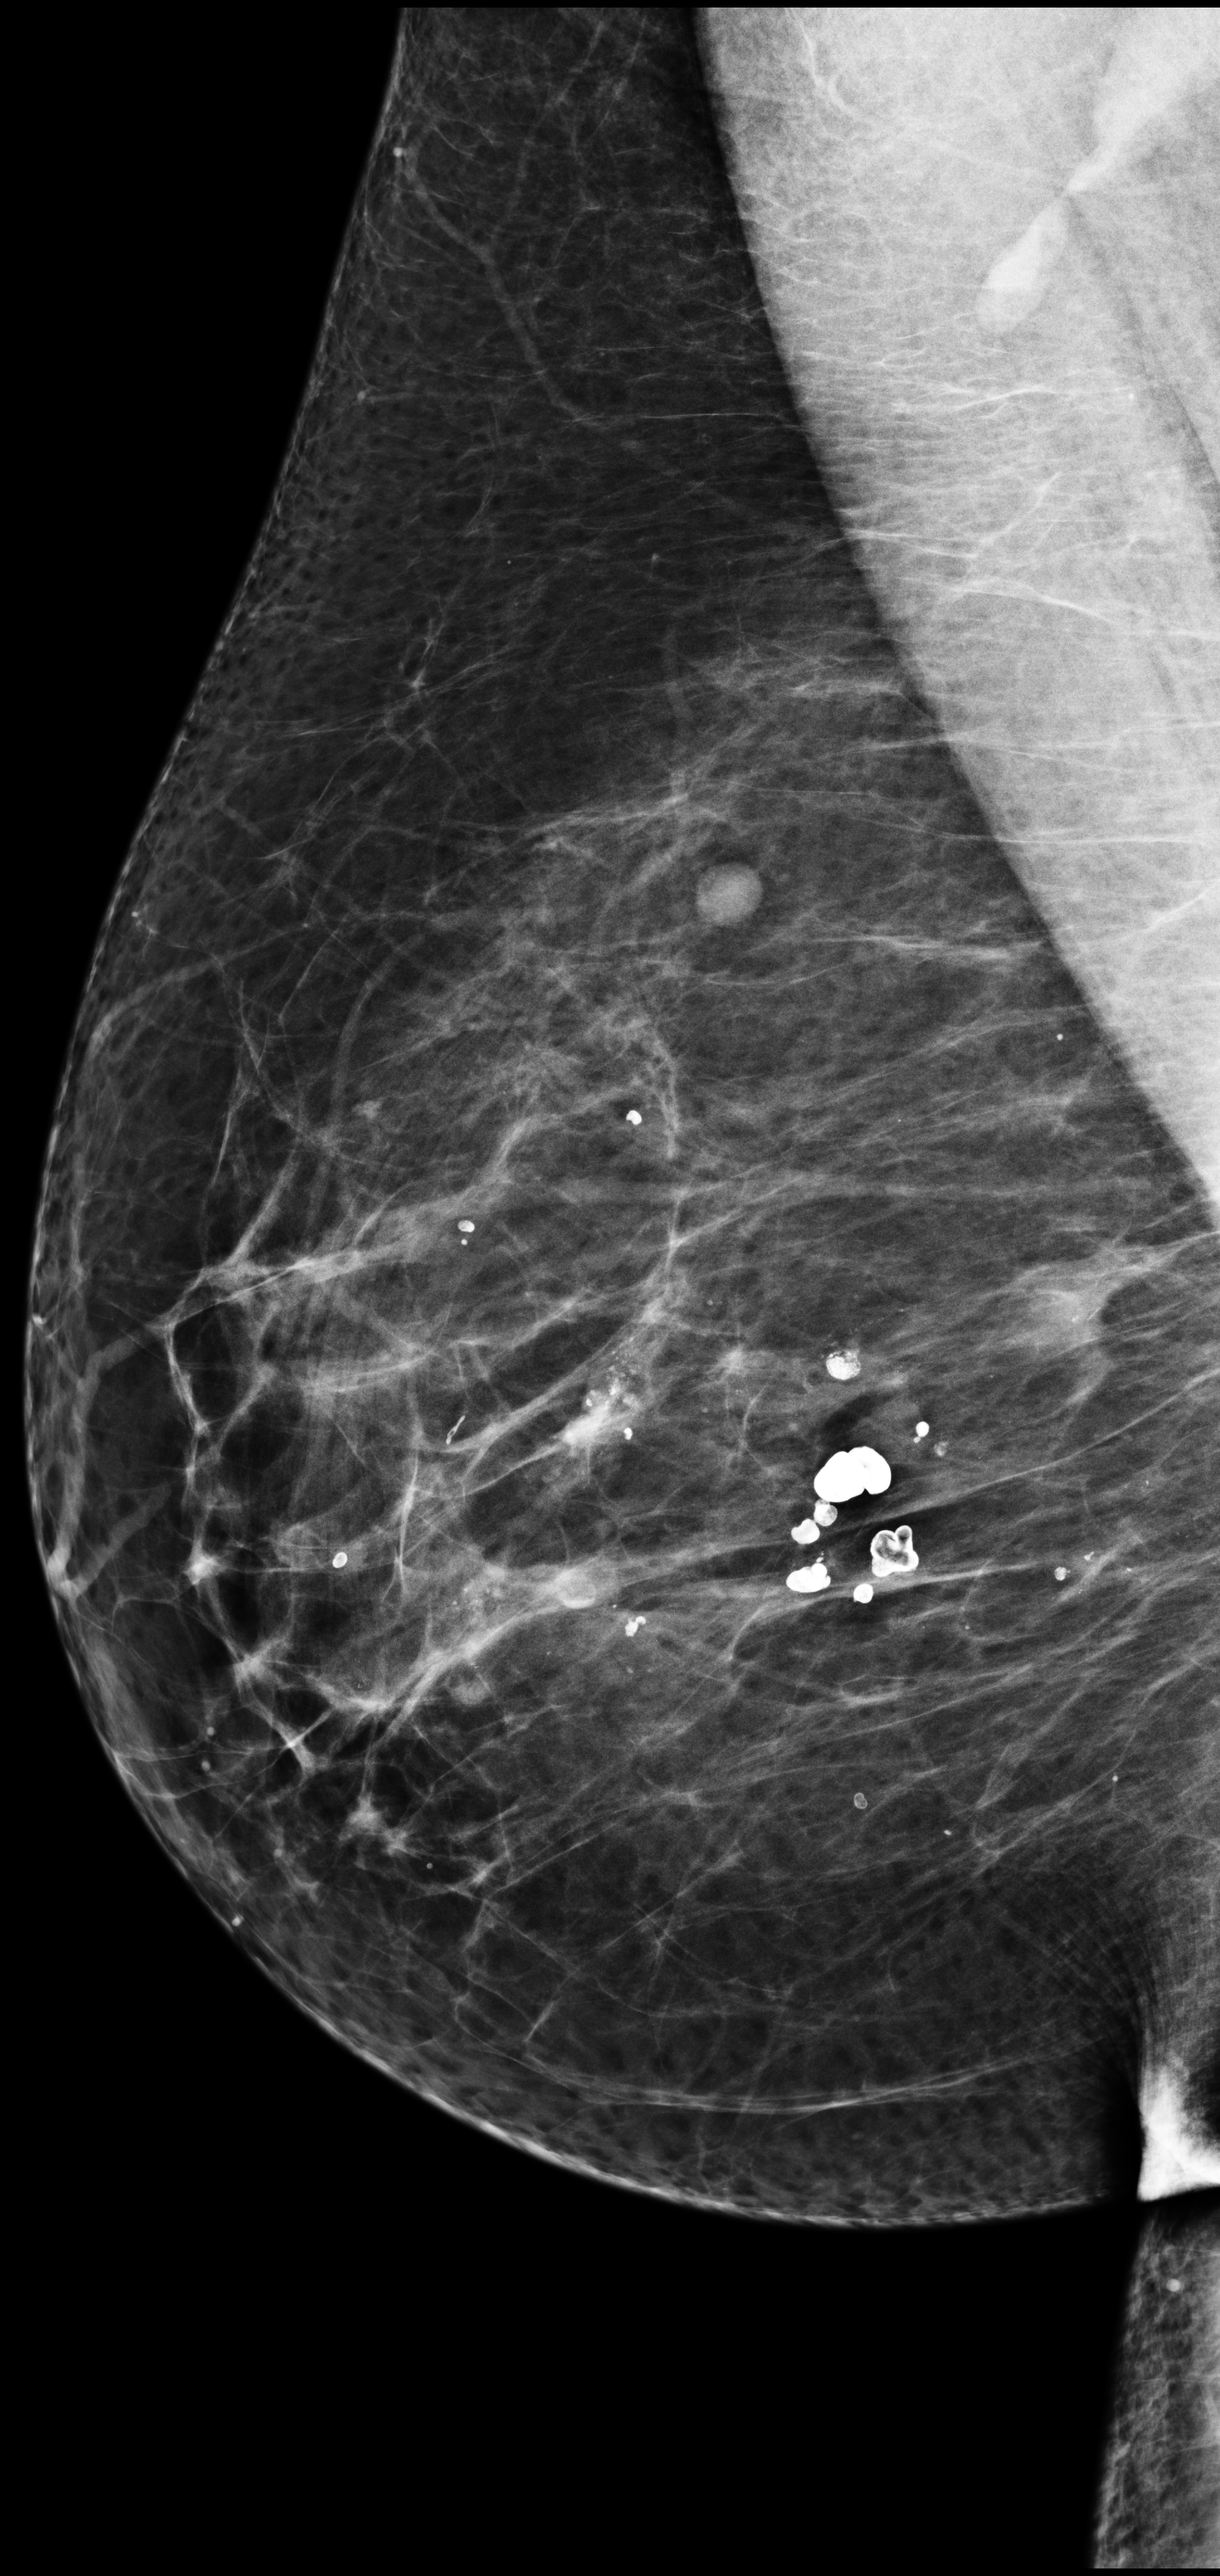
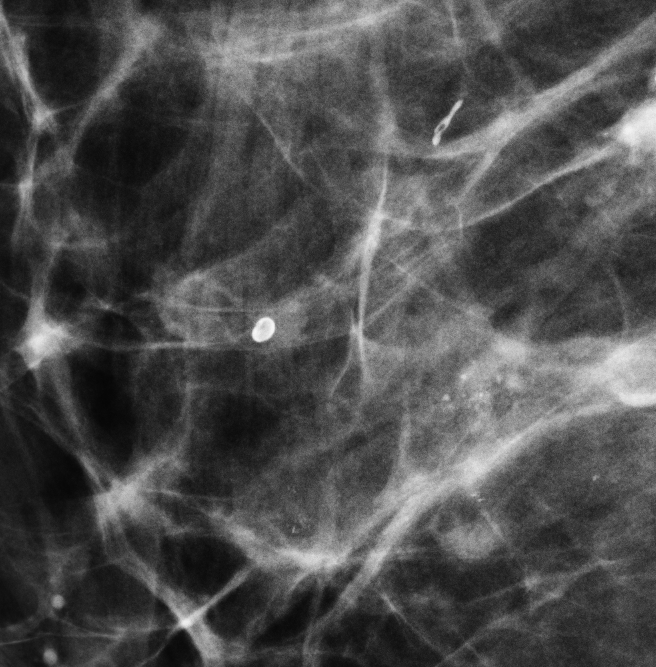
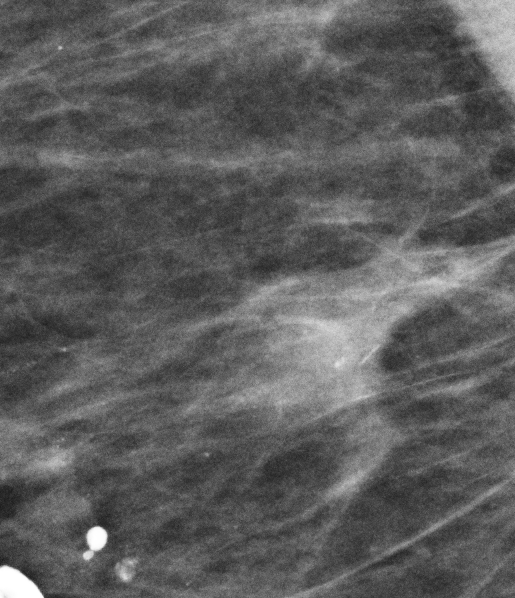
Examination: mammography. Right breast, mediolateral oblique view.
The image comes from a Hologic system.
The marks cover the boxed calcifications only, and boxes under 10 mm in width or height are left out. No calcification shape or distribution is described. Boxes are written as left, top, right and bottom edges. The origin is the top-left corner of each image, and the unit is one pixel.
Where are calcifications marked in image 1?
Microcalcifications are marked in image 1 (two boxes): (left=423, top=1545, right=543, bottom=1701) and (left=982, top=1228, right=1143, bottom=1417).
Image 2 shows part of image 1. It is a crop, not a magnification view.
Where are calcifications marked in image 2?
Within this crop (image 2) the box around the marked calcifications lies at (left=396, top=306, right=587, bottom=554).
Image 2 contains the first of the boxes listed for image 1.
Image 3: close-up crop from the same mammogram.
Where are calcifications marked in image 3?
In image 3, one box marks microcalcifications, at (left=192, top=218, right=448, bottom=519).
Image 3 contains the second of the boxes listed for image 1.